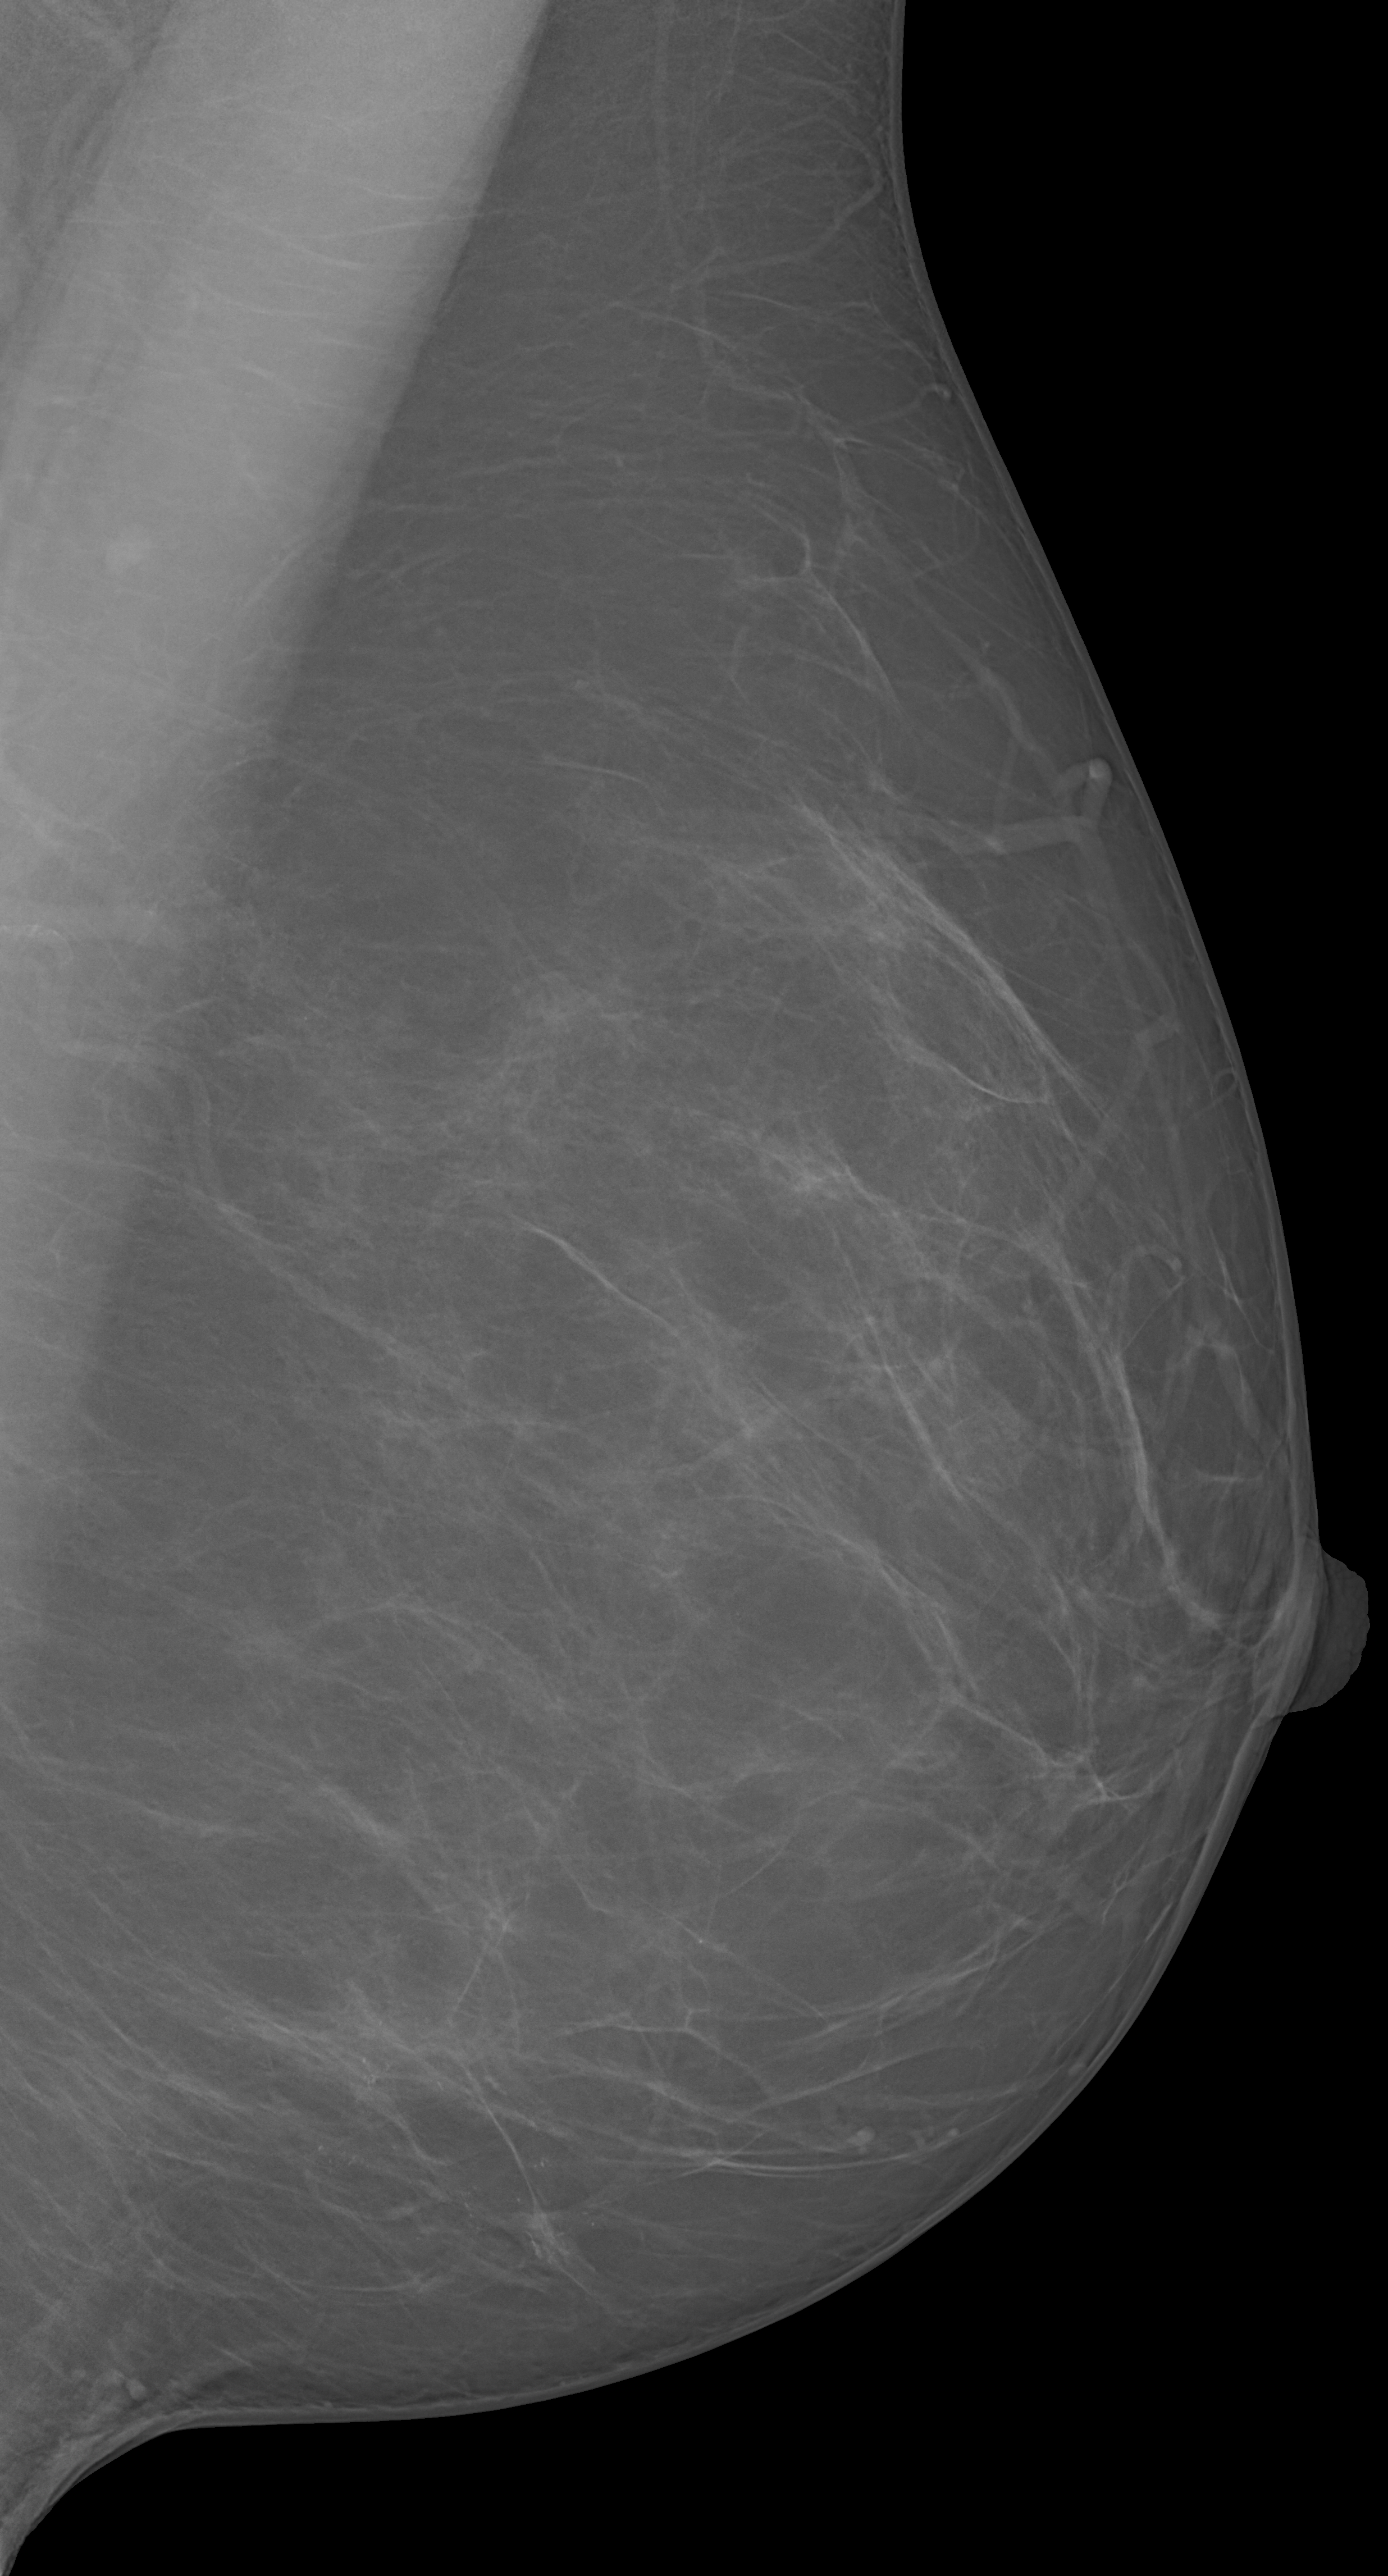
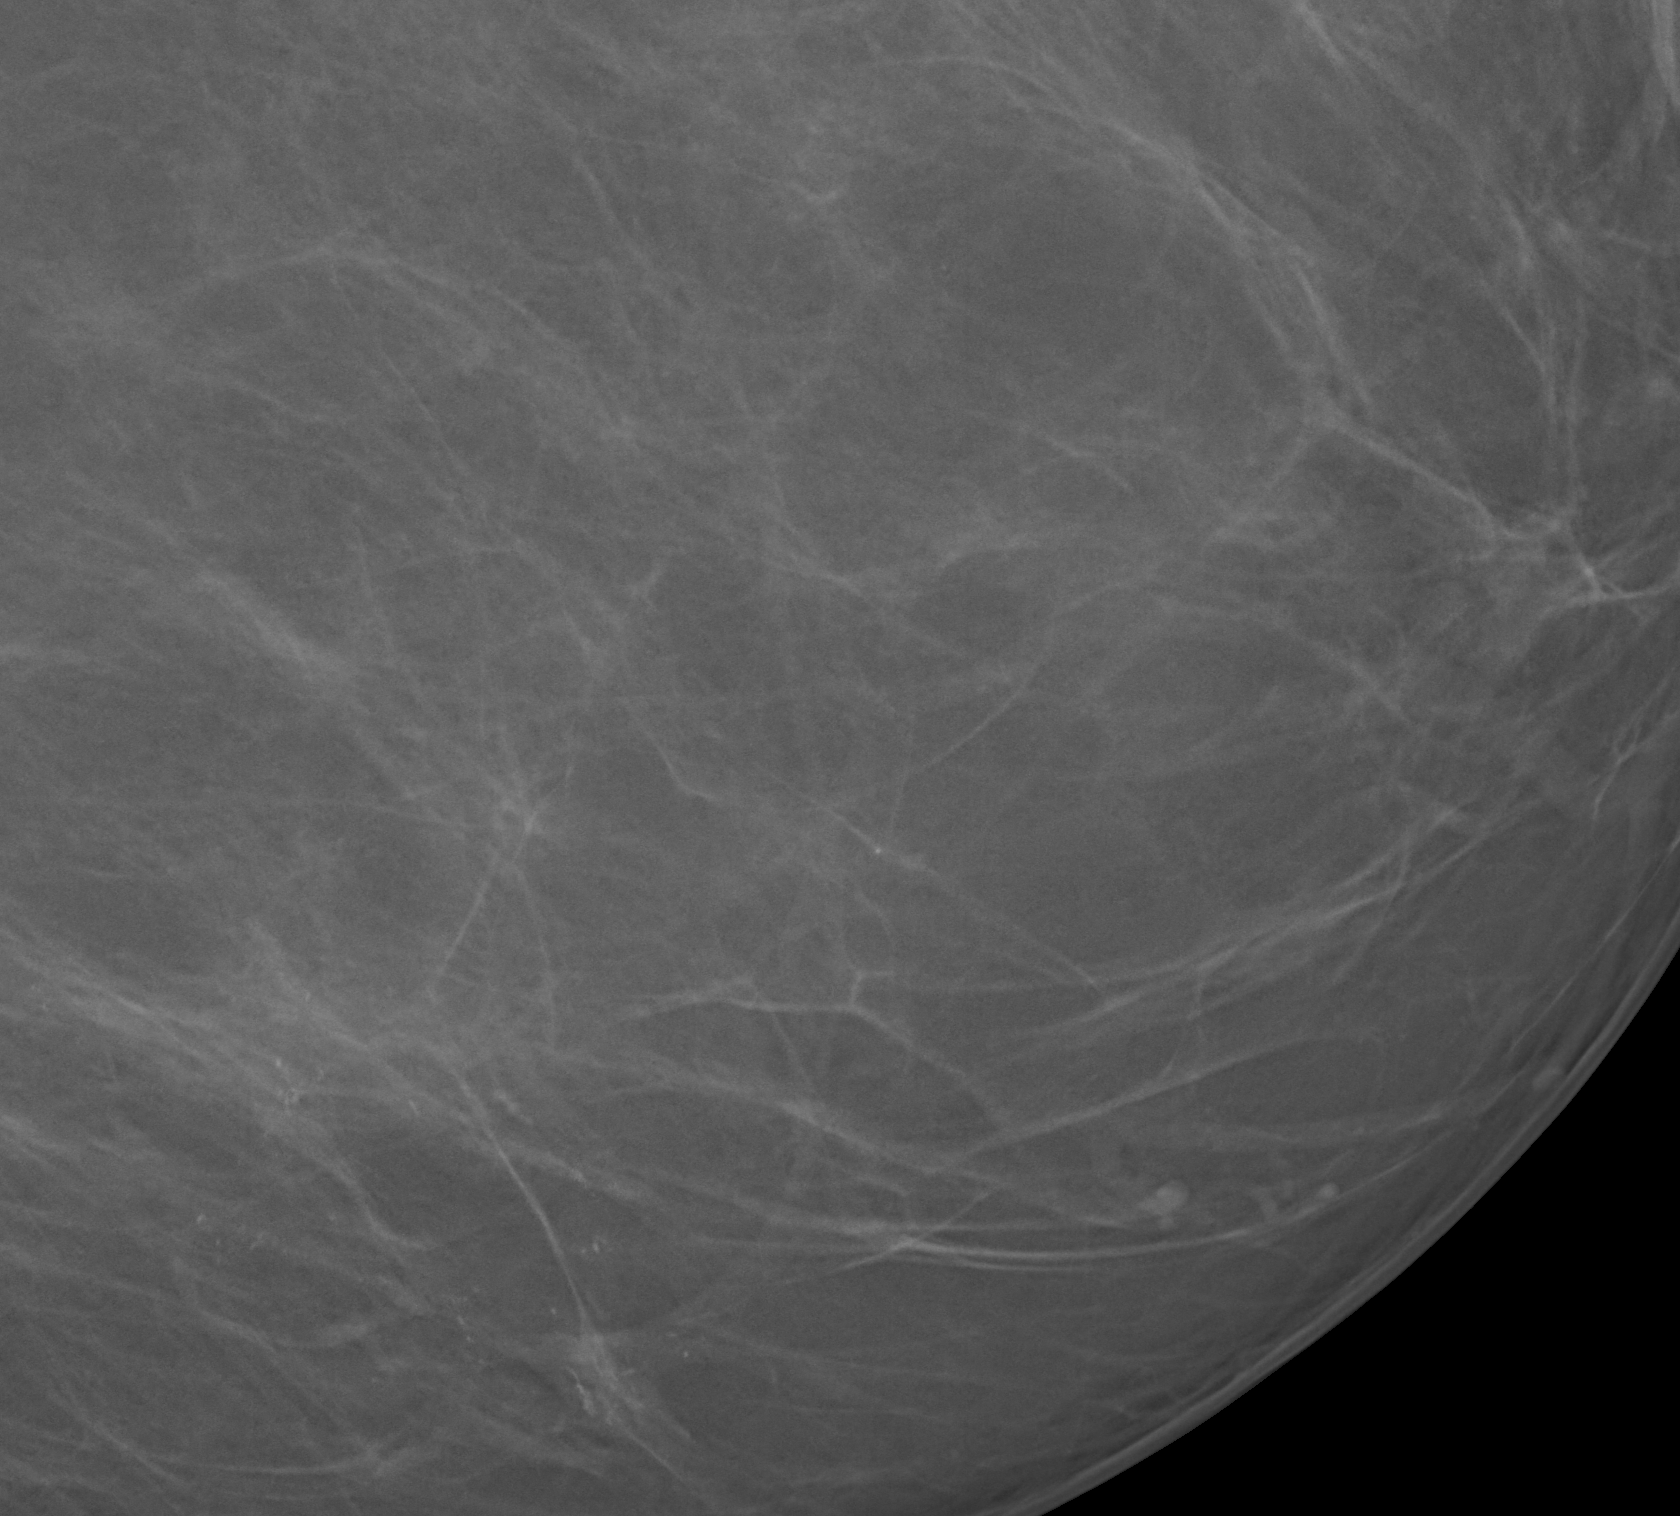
Mammogram of the left breast, mediolateral oblique (MLO) view.
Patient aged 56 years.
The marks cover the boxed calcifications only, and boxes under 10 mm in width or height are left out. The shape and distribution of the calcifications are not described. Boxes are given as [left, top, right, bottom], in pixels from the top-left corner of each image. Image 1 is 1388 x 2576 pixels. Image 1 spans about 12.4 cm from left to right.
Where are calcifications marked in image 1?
The radiologists marked microcalcifications in image 1: [277, 2015, 658, 2279].
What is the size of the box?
The box measures about 34 x 24 mm (width x height).
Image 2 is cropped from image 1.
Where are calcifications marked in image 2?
Microcalcifications are marked in image 2 (one box): [124, 981, 801, 1452].